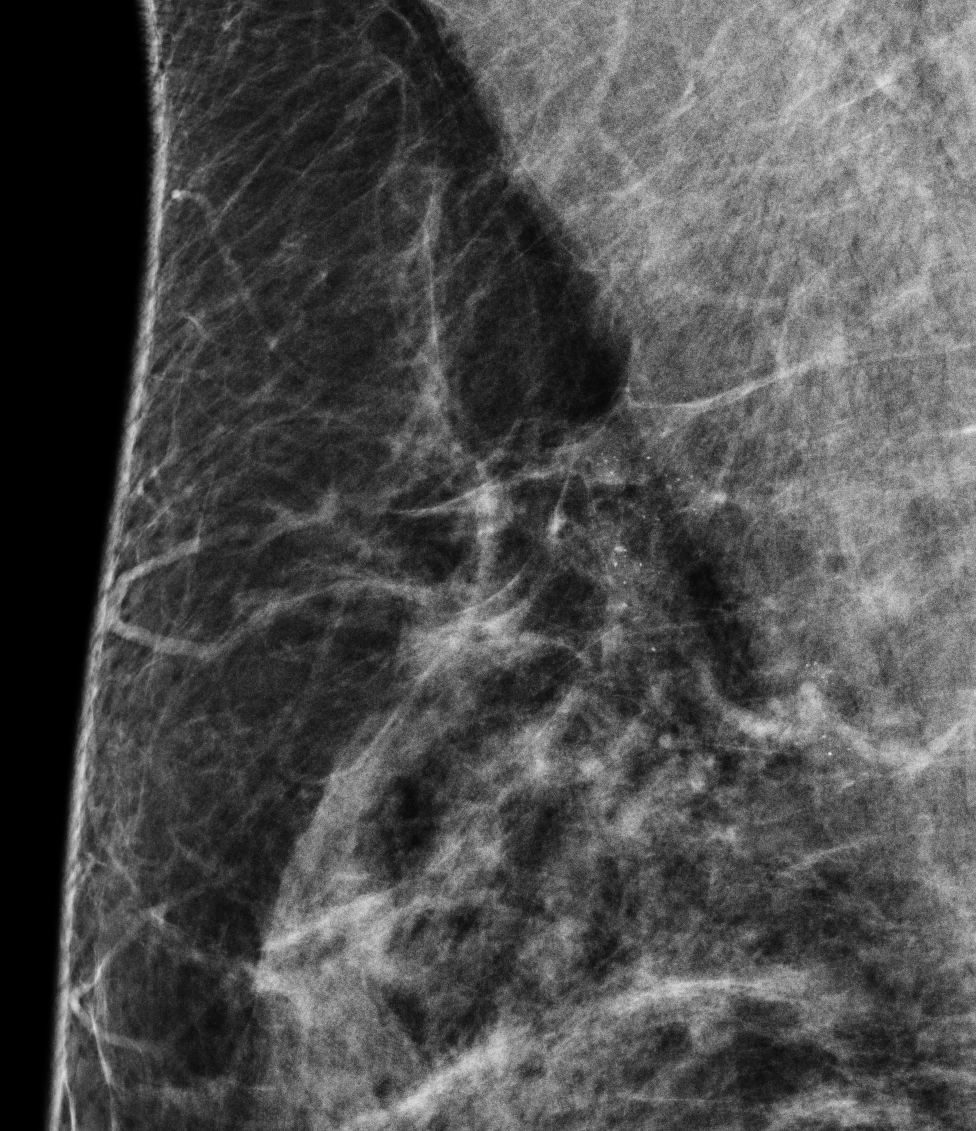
Cropped detail of a digital mammogram.
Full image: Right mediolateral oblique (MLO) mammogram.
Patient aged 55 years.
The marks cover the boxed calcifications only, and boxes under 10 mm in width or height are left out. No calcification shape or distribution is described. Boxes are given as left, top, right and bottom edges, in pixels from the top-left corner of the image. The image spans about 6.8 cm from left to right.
Marked calcifications: (left=552, top=407, right=886, bottom=771)
Box size (width x height): about 23 x 25 mm